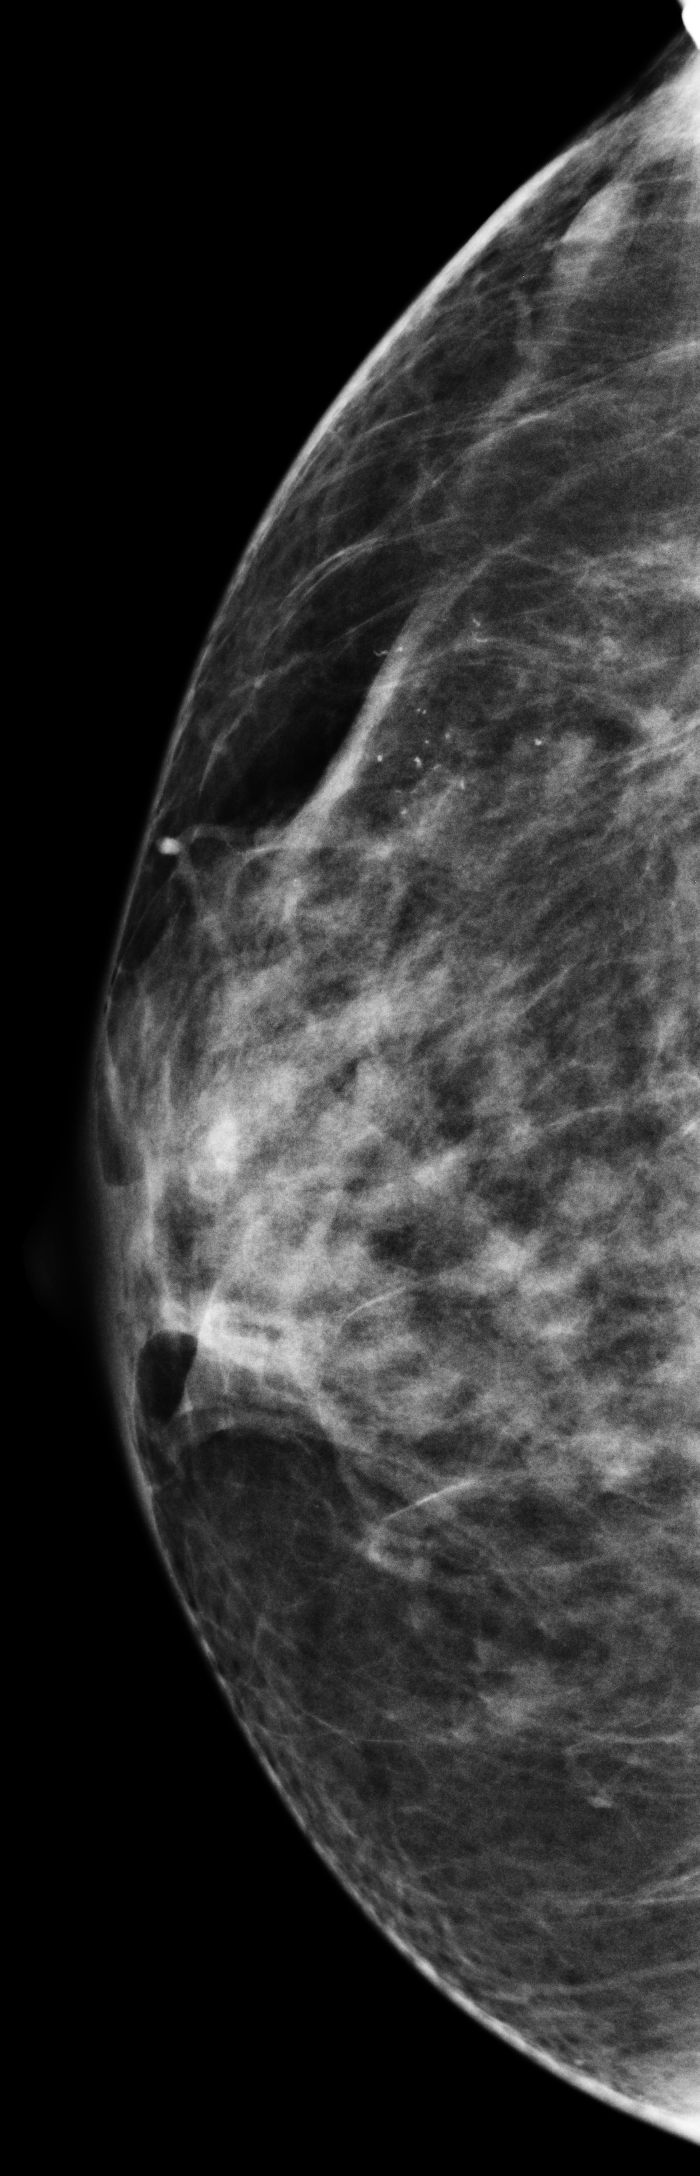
CC view, right breast, digital mammogram.
The image comes from a Hologic system.
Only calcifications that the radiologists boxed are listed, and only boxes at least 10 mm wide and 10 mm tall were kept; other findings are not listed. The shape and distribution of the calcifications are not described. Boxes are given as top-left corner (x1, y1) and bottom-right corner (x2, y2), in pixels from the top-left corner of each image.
In image 1, one box marks microcalcifications, at (x1=356, y1=612, x2=556, y2=825).
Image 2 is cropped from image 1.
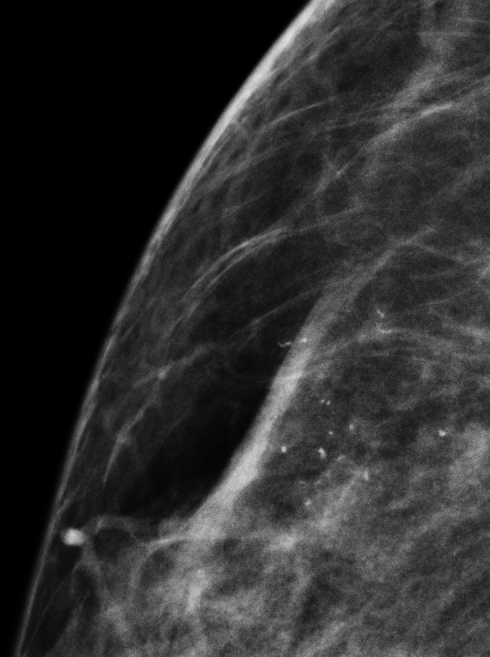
Within this crop (image 2) the box around the marked calcifications lies at (x1=260, y1=303, x2=460, y2=516).